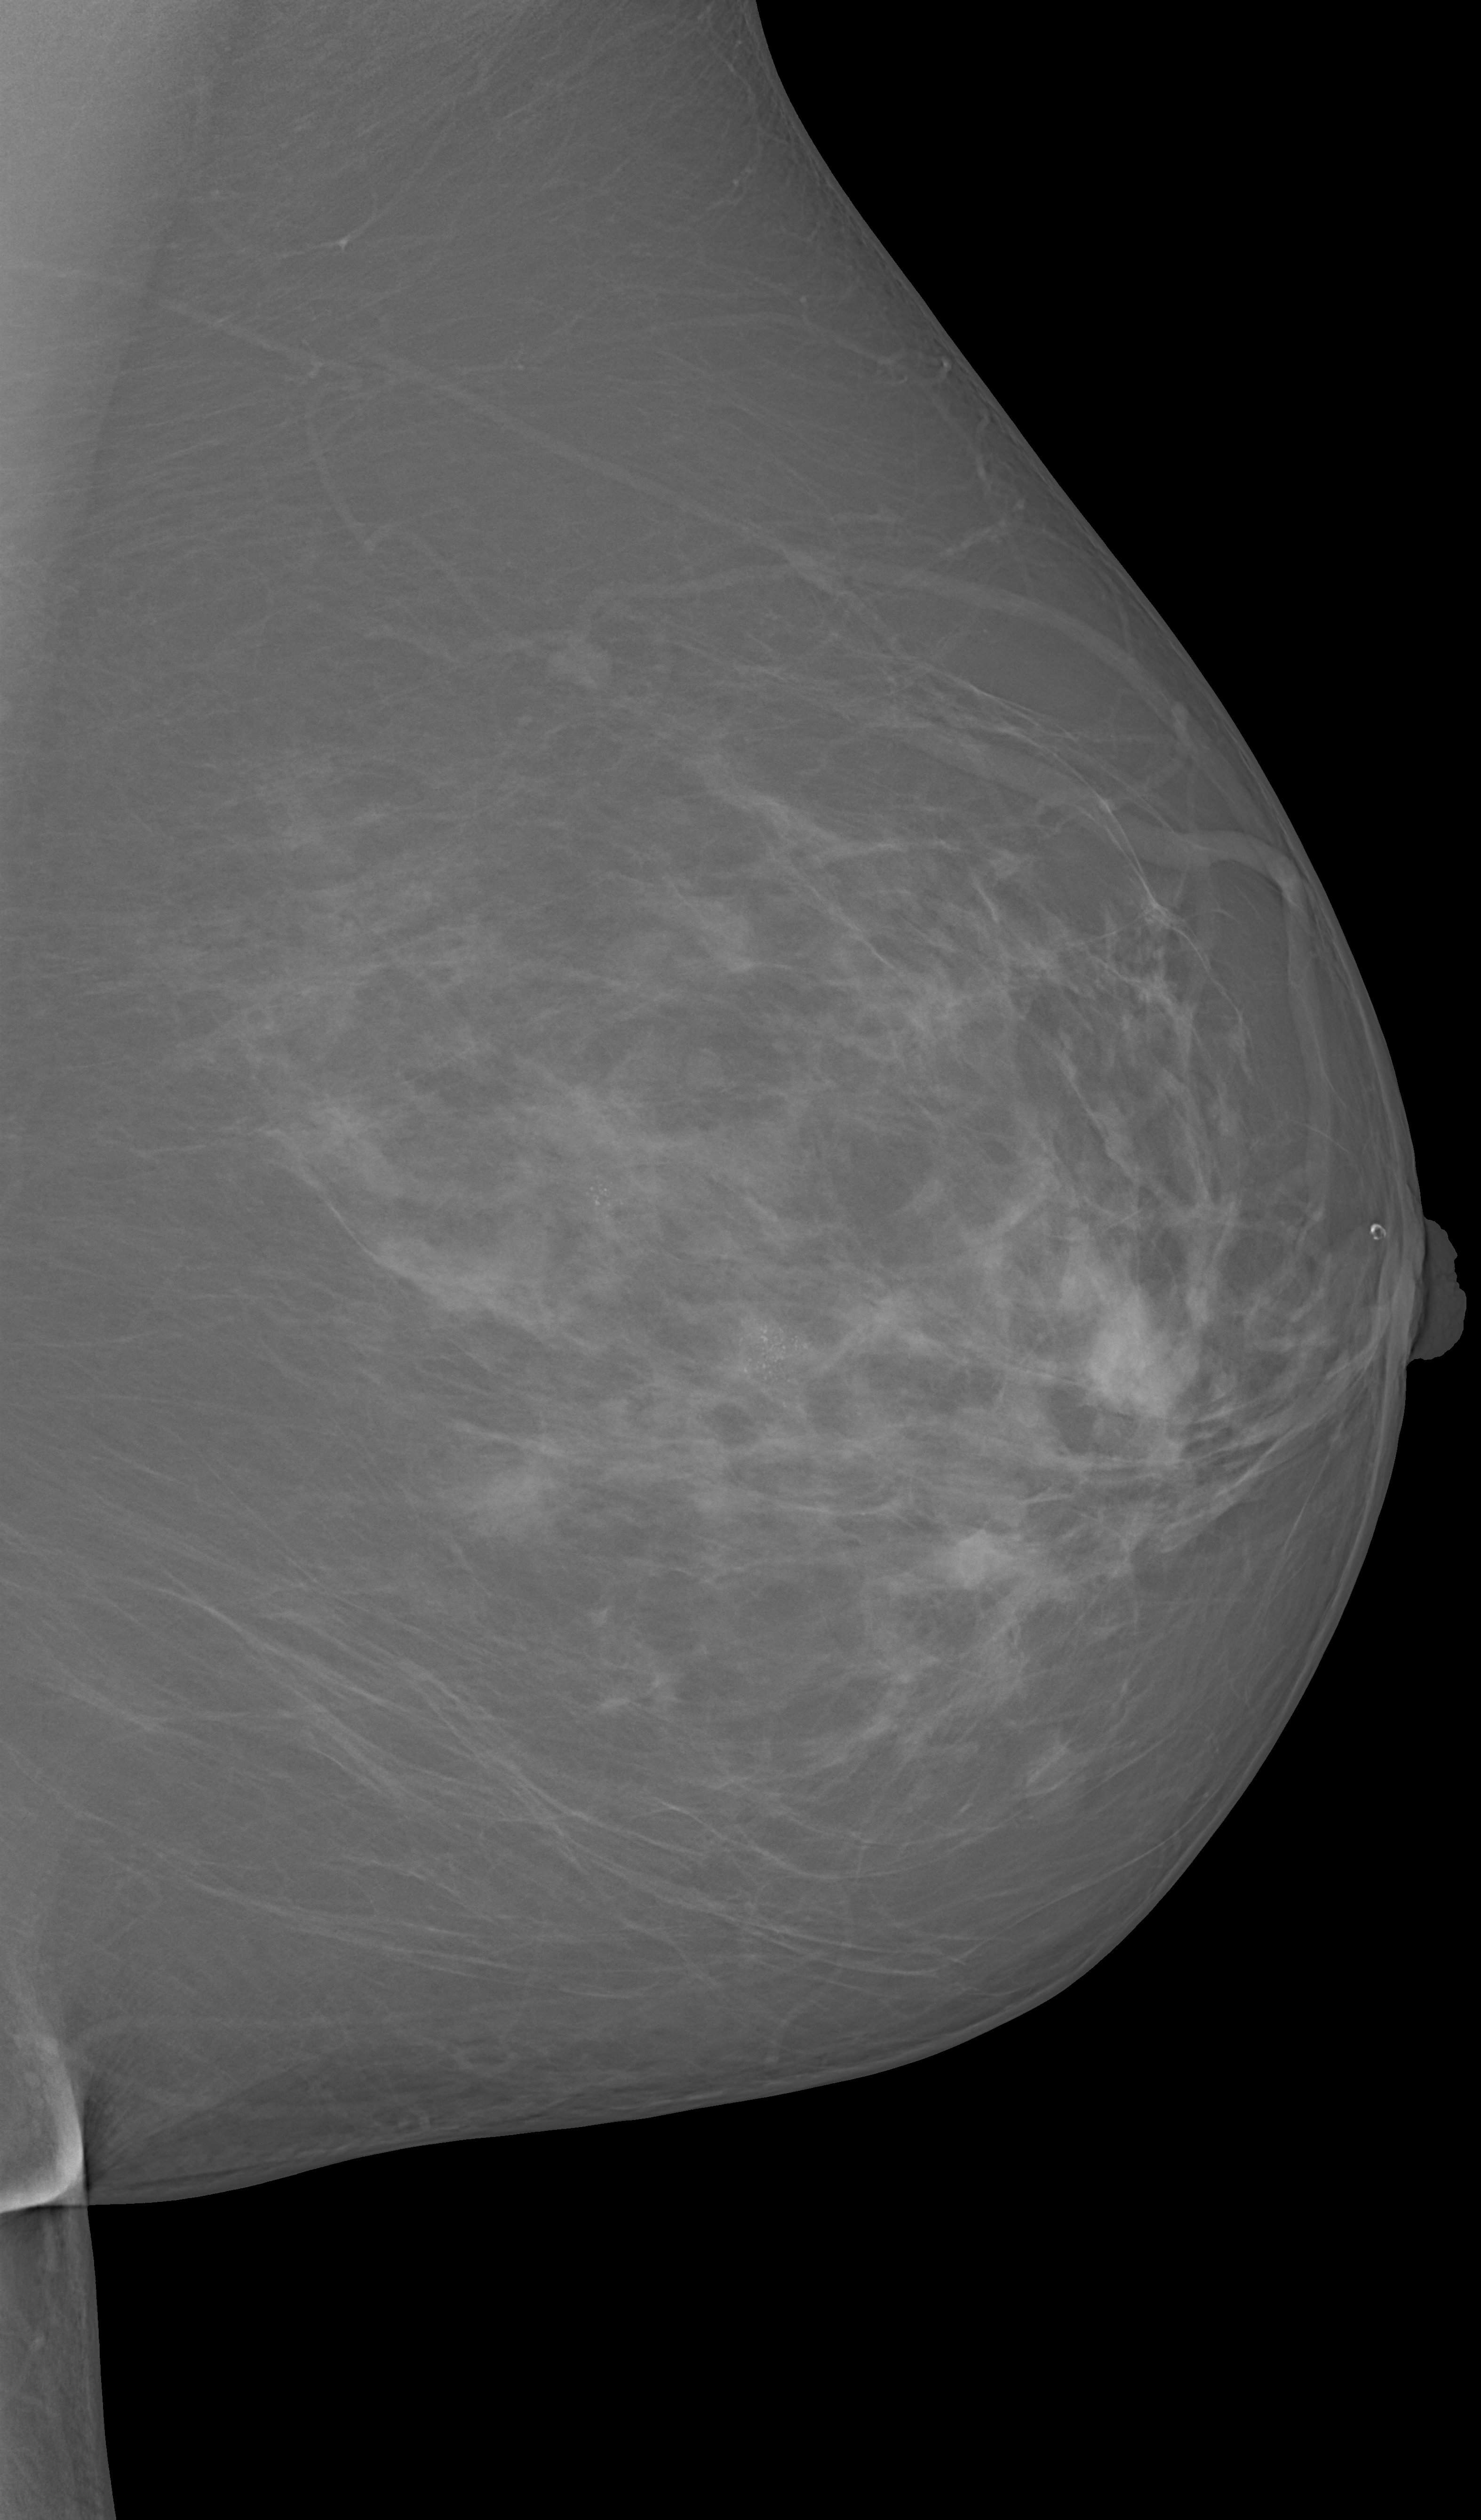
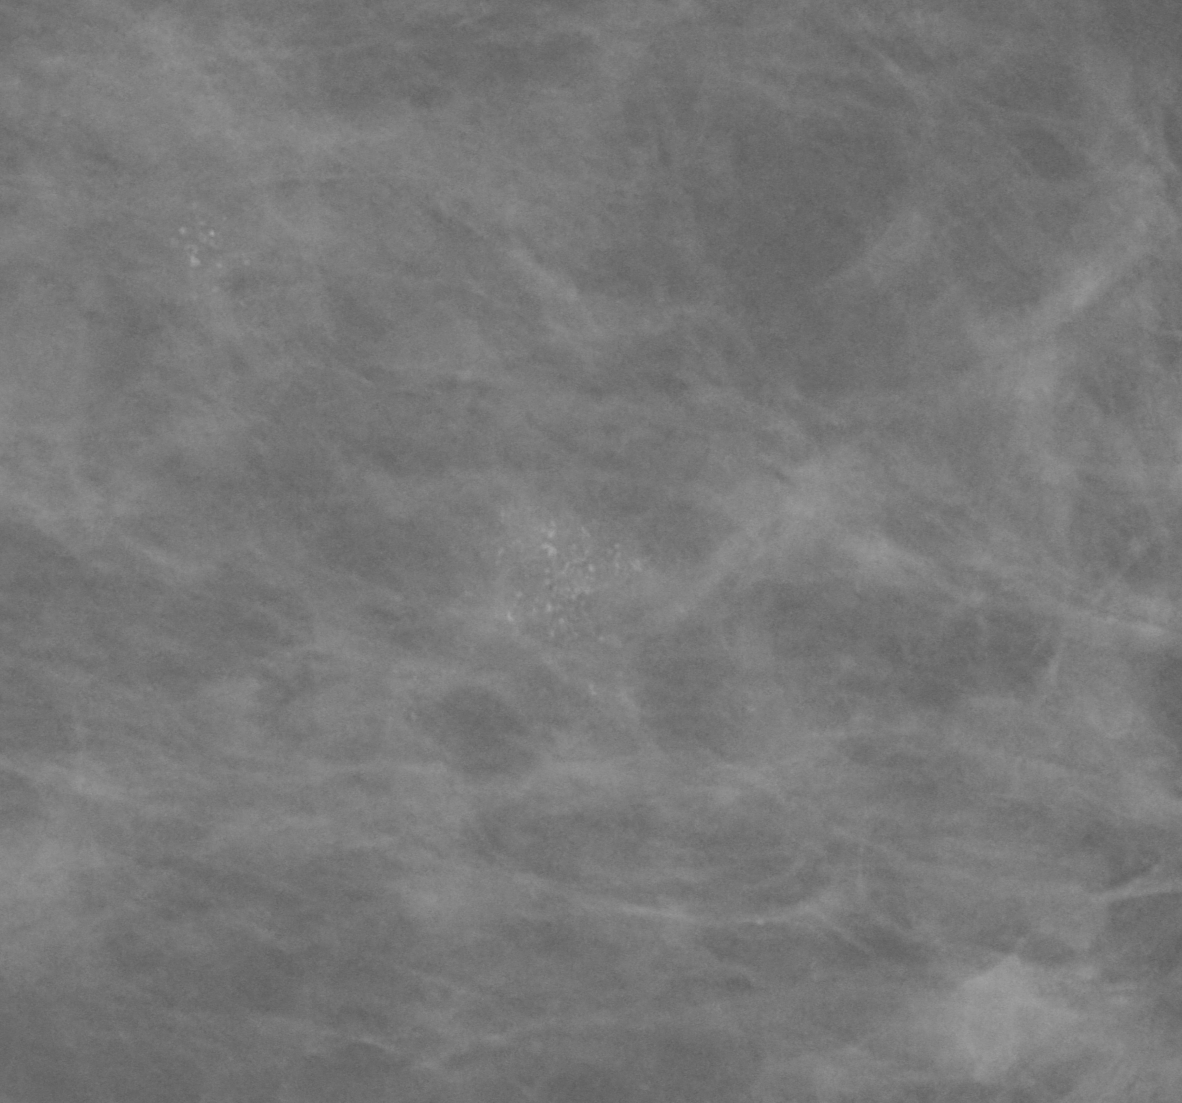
This is the MLO view of the left breast.
Mammography unit: Philips.
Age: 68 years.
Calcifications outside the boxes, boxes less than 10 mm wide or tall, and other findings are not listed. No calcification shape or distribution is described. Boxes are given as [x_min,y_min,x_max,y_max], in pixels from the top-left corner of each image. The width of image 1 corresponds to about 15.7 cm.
The radiologists marked calcifications in image 1: [561,1159,814,1406].
The box measures about 27 x 26 mm (width x height).
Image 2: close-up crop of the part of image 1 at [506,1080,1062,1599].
Within this crop (image 2) the box around the marked calcifications lies at [118,168,655,693].